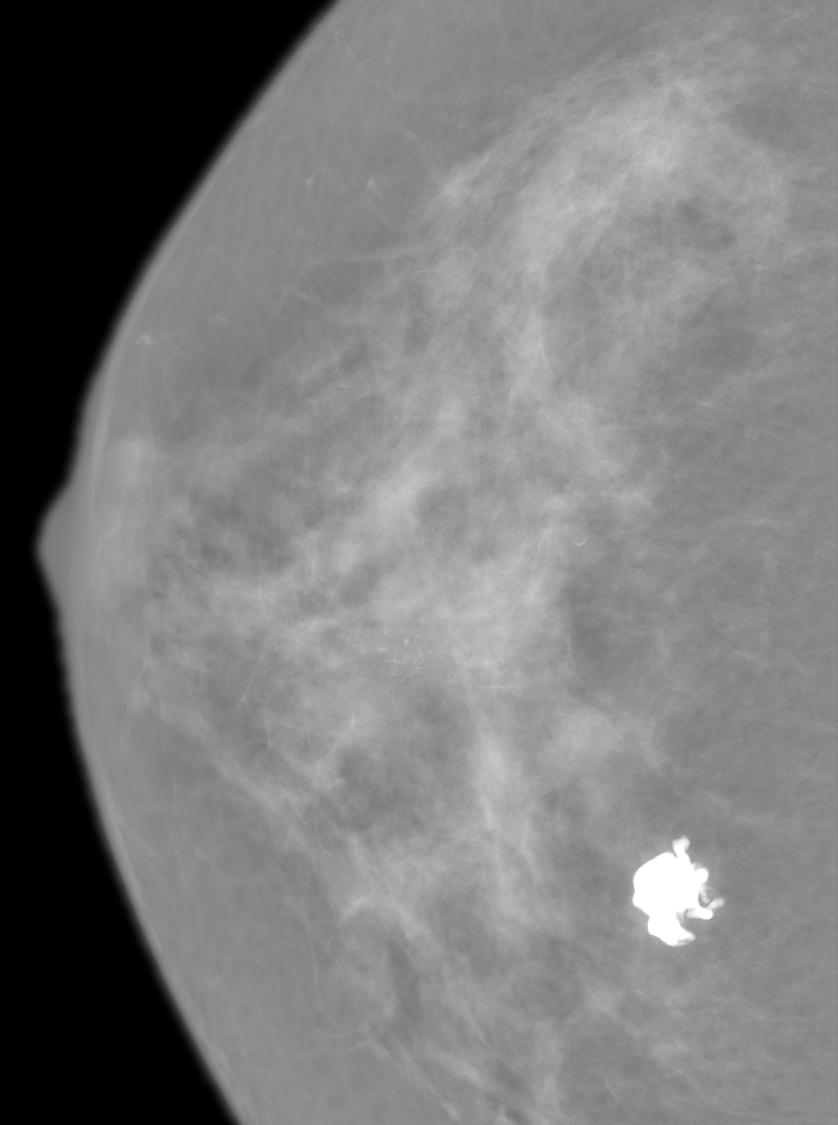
Cropped detail of a digital mammogram.
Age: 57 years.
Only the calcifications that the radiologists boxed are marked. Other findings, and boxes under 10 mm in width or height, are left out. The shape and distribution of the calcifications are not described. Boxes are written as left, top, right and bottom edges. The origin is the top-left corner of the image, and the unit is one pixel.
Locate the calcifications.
The radiologists marked microcalcifications: (left=340, top=536, right=594, bottom=709).